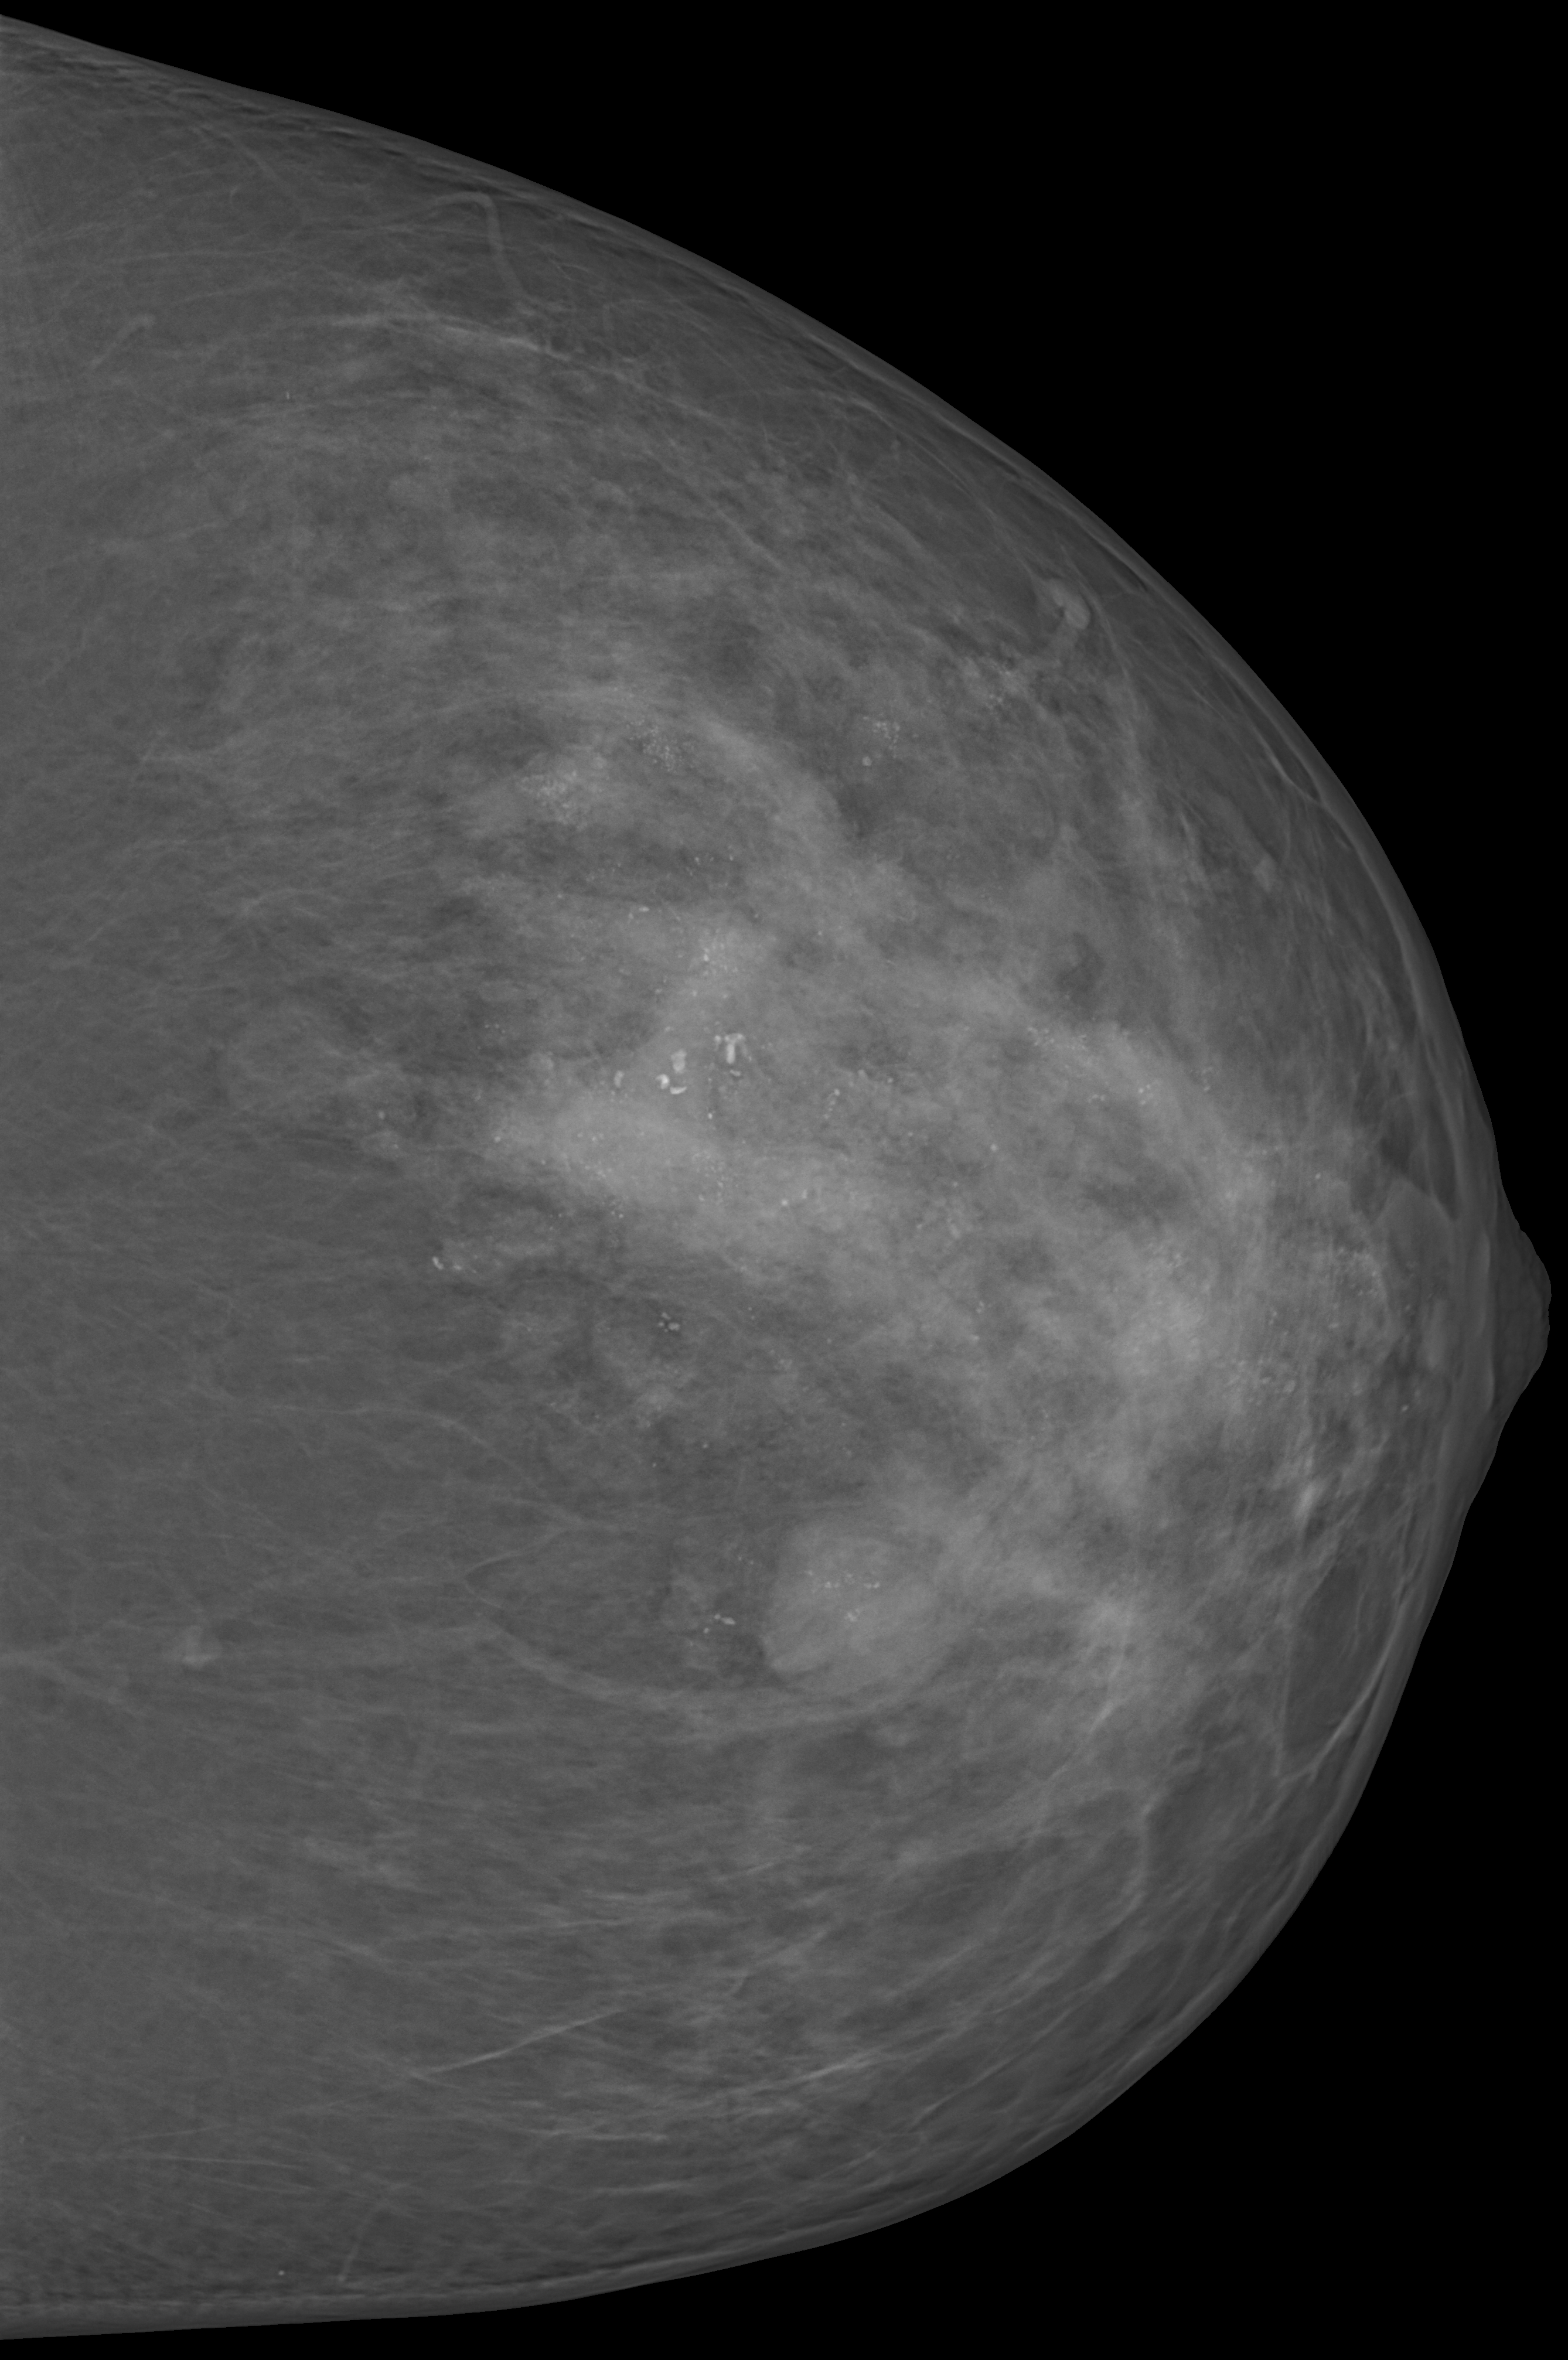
Mammogram of the left breast, CC view.
Mammography unit: Philips.
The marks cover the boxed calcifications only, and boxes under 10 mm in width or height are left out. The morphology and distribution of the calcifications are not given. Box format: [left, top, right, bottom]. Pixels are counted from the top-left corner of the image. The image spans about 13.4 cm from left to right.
{"finding": "calcifications", "boxes": [[404, 665, 1384, 1717]], "box_sizes": ["84 x 90 mm"]}